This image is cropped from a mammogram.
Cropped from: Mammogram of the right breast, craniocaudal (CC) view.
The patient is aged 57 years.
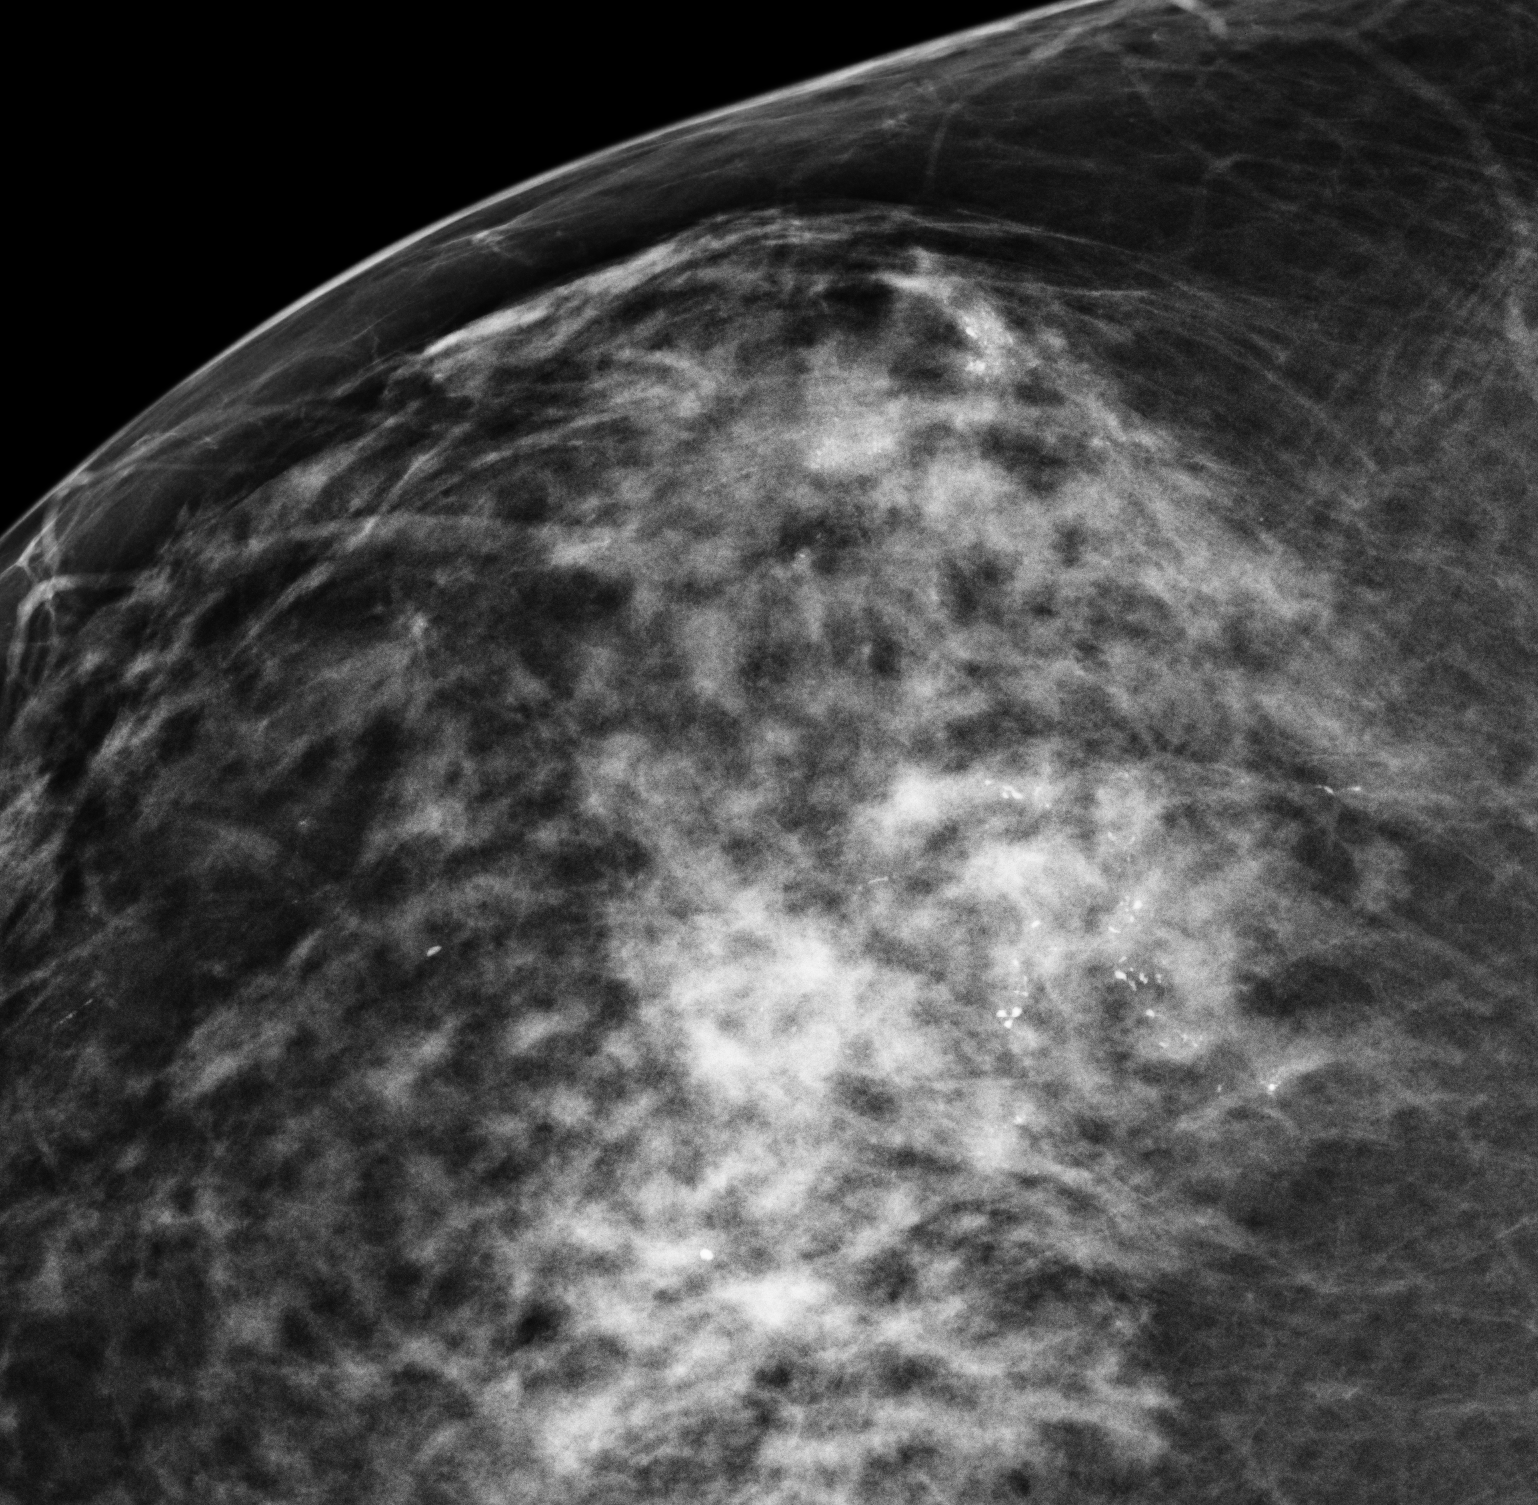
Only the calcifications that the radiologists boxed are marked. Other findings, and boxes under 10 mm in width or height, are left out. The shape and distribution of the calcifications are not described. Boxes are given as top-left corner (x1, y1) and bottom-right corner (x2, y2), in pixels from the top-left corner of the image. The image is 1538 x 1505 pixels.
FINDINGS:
In the image, one box marks microcalcifications, at (x1=924, y1=752, x2=1376, y2=1133).